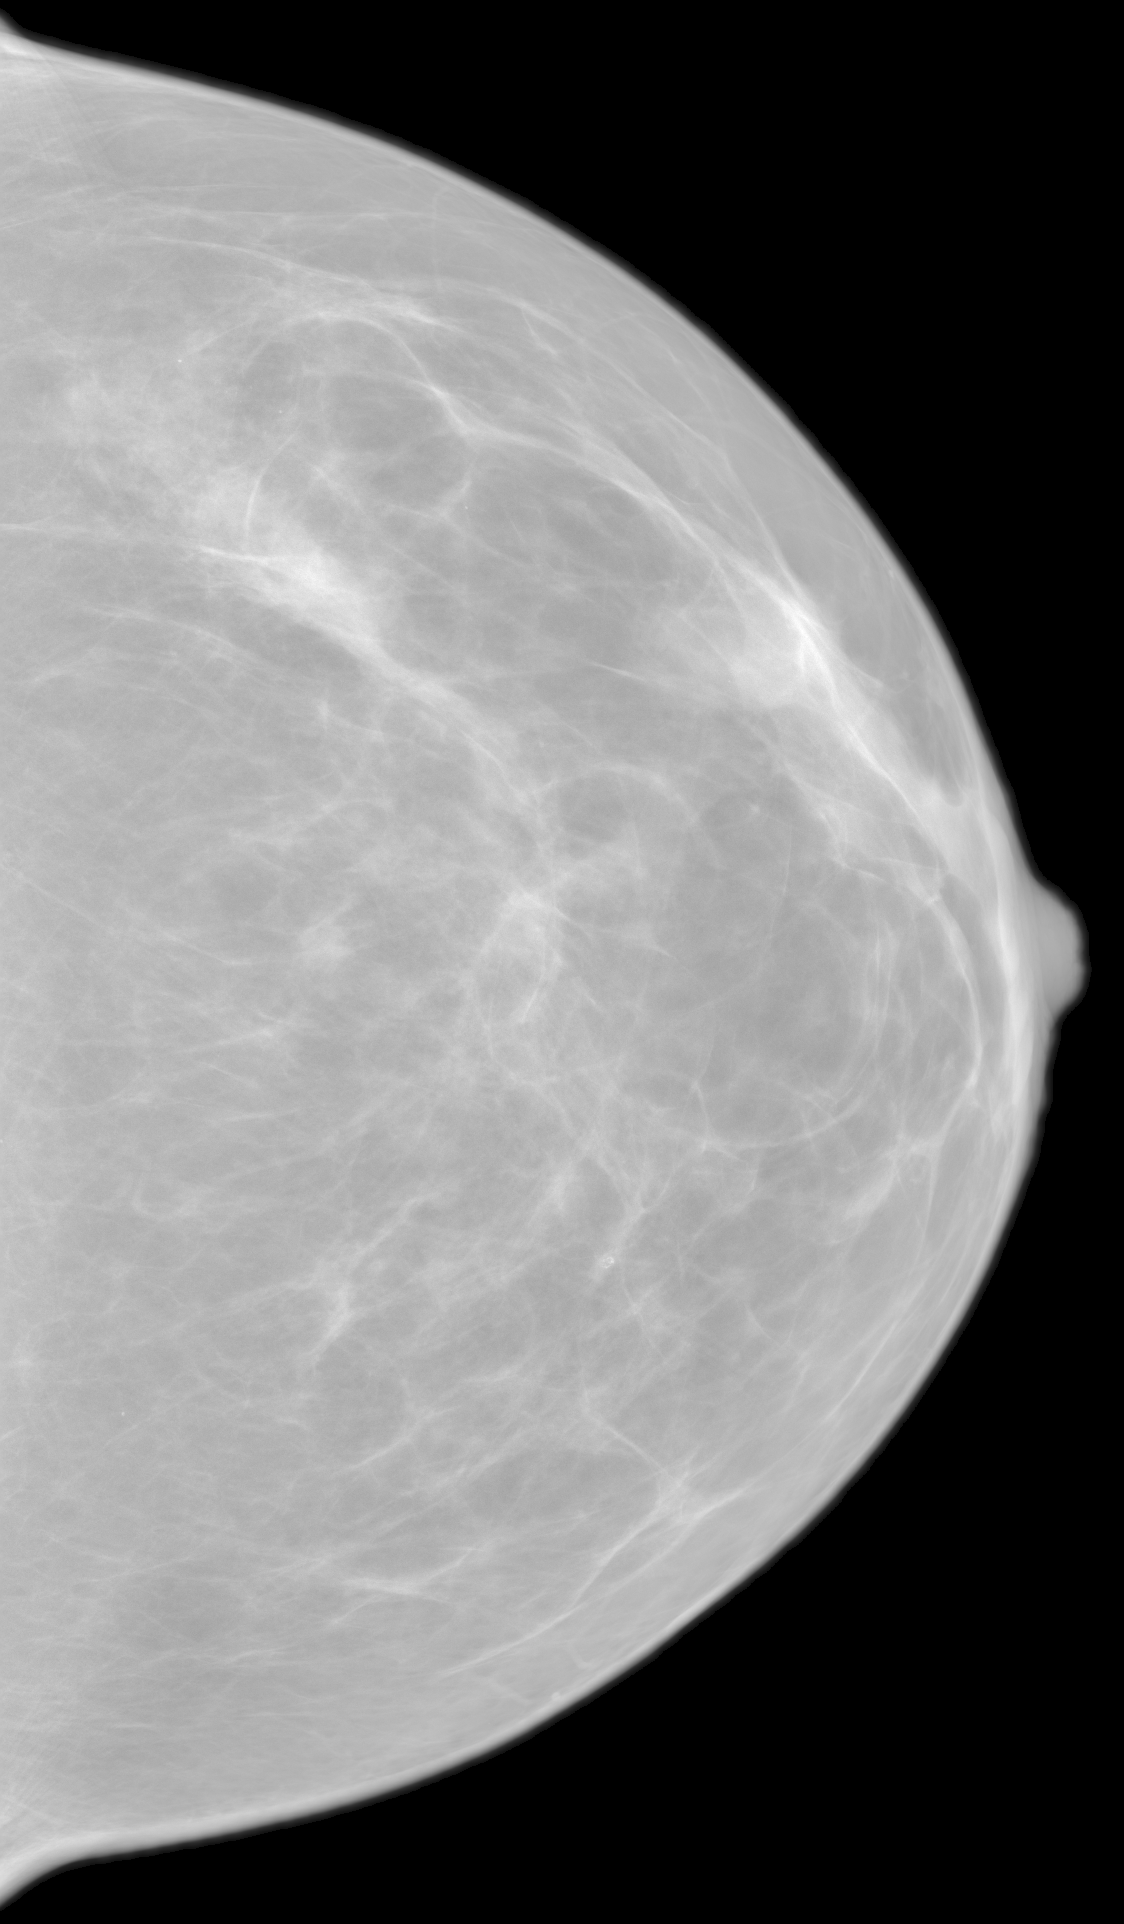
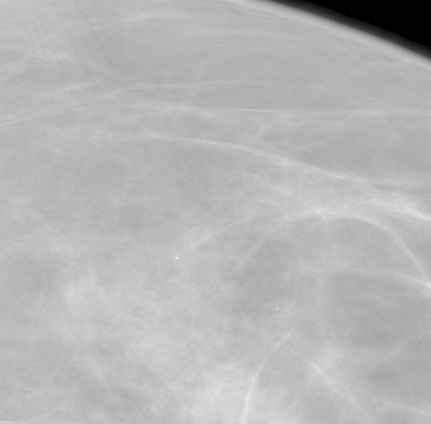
Left craniocaudal mammogram.
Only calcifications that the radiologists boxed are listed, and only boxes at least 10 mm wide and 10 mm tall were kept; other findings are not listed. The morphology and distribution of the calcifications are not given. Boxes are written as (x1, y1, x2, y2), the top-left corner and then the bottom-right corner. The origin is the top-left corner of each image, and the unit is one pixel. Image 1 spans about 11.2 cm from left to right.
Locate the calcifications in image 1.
Calcifications are marked in image 1 (one box): (163, 338, 332, 457).
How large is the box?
Size of the box: about 17 x 12 mm (width x height).
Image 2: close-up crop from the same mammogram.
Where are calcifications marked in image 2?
In image 2, the box around the marked calcifications lies at (160, 235, 329, 354).